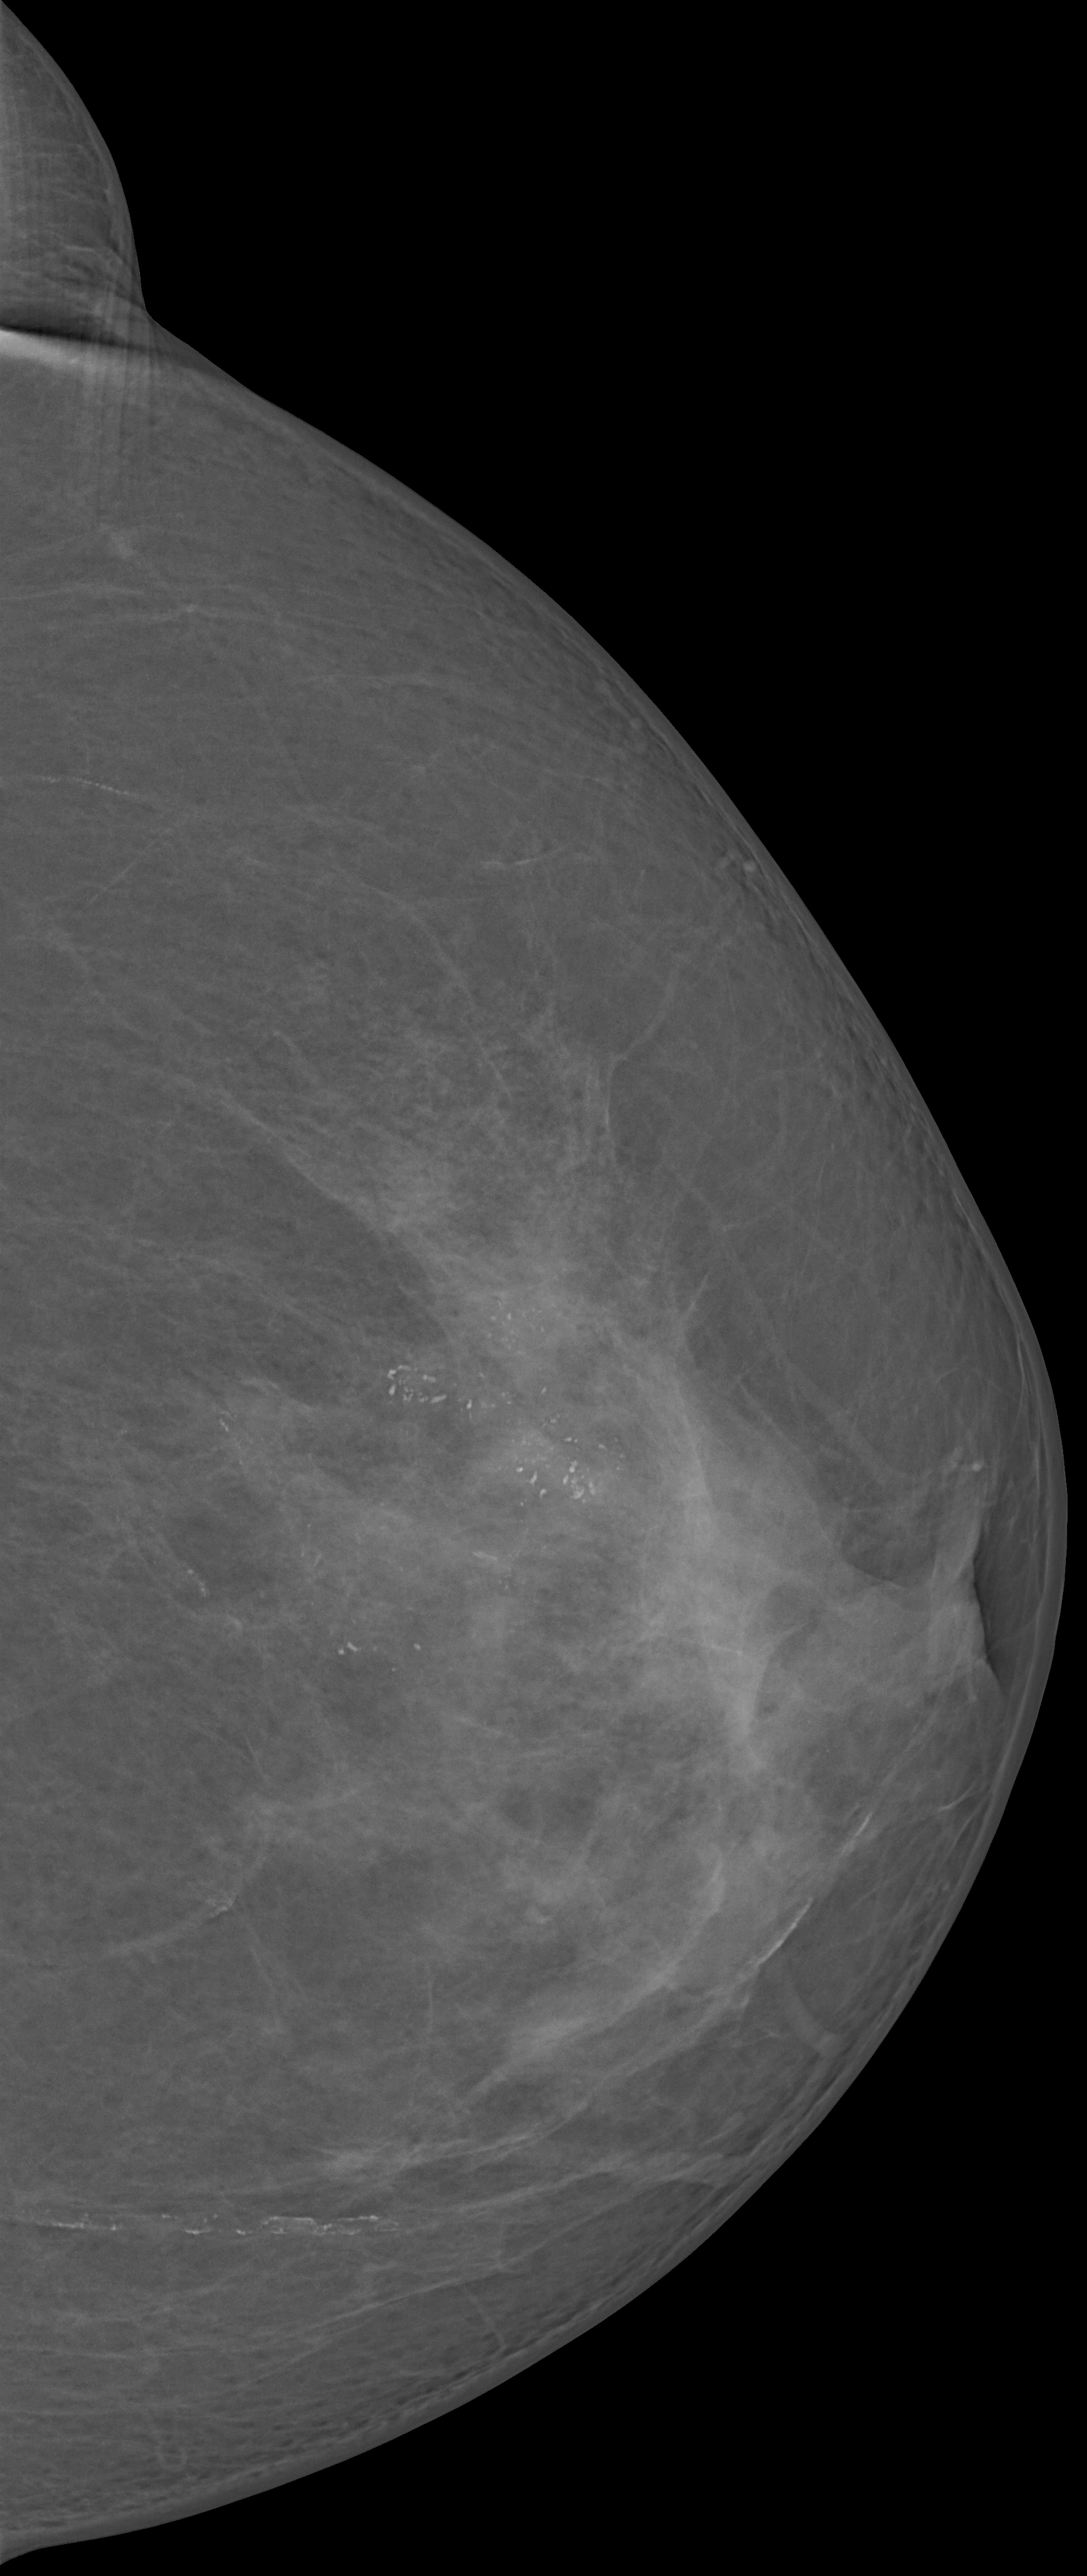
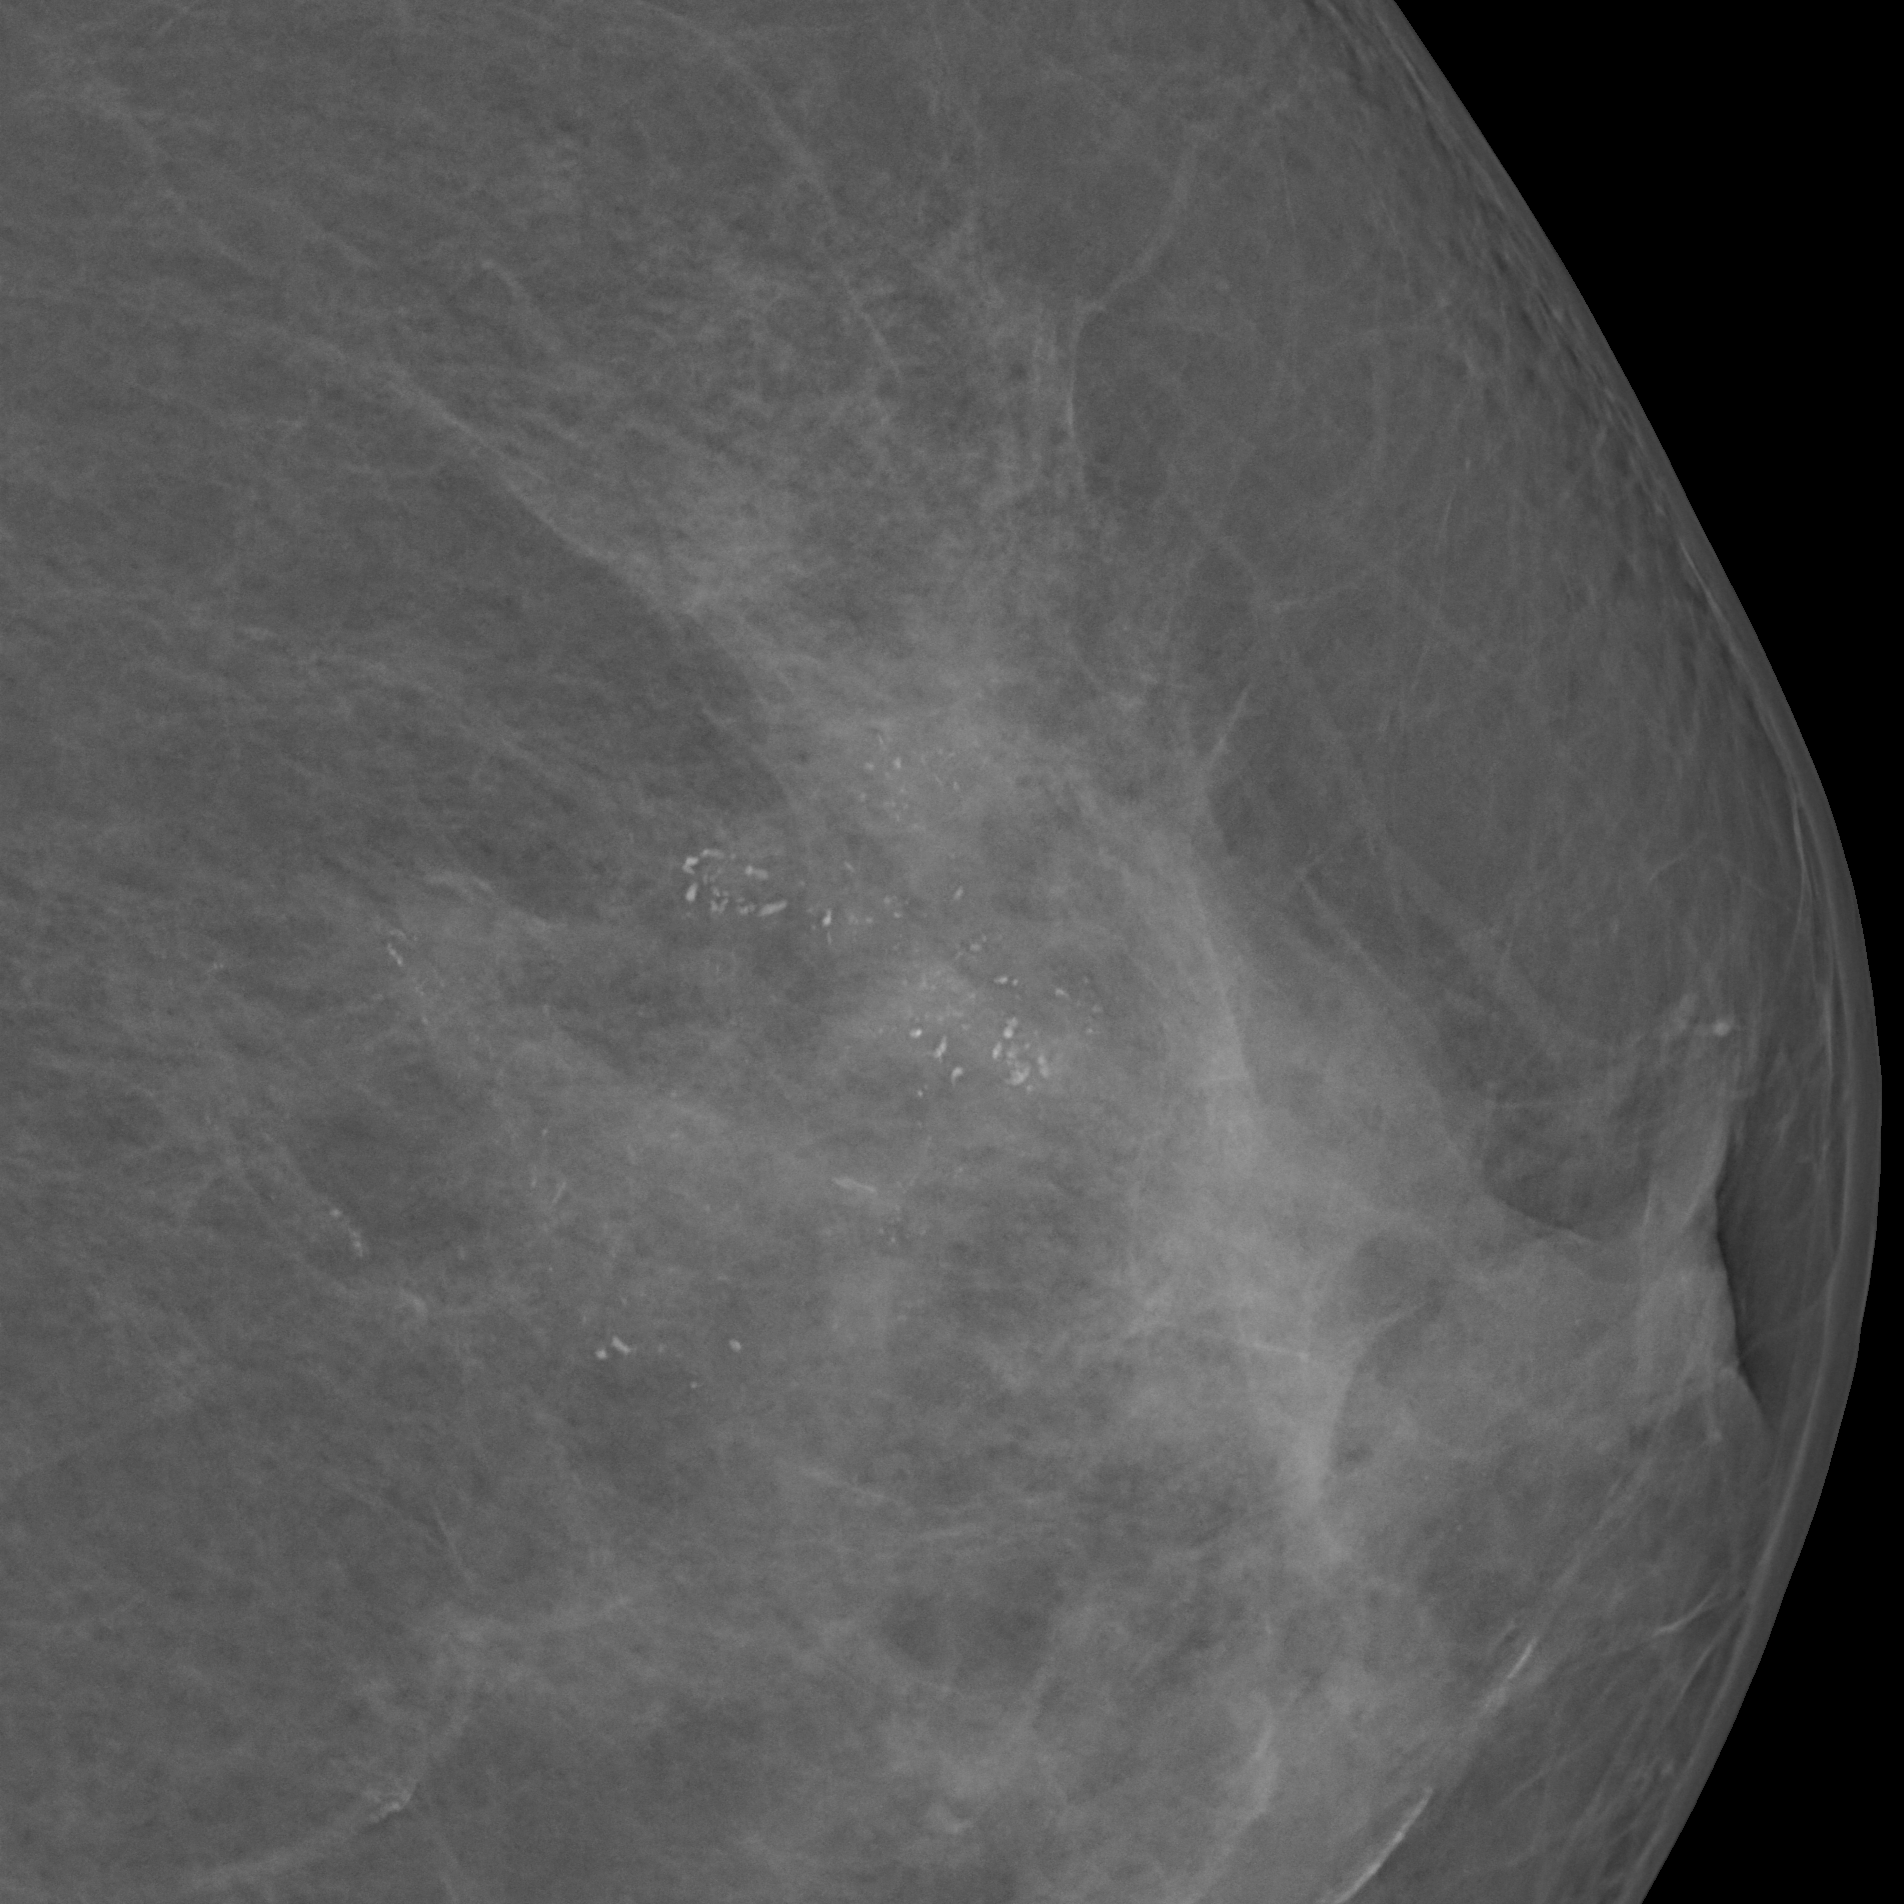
Left craniocaudal (CC) mammogram.
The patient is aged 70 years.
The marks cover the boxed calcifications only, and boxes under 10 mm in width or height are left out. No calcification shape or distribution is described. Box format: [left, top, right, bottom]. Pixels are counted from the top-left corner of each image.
The radiologists marked calcifications in image 1: [169, 1295, 666, 1668].
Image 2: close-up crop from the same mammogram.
Marked in image 2: calcifications, at [298, 725, 1174, 1383].